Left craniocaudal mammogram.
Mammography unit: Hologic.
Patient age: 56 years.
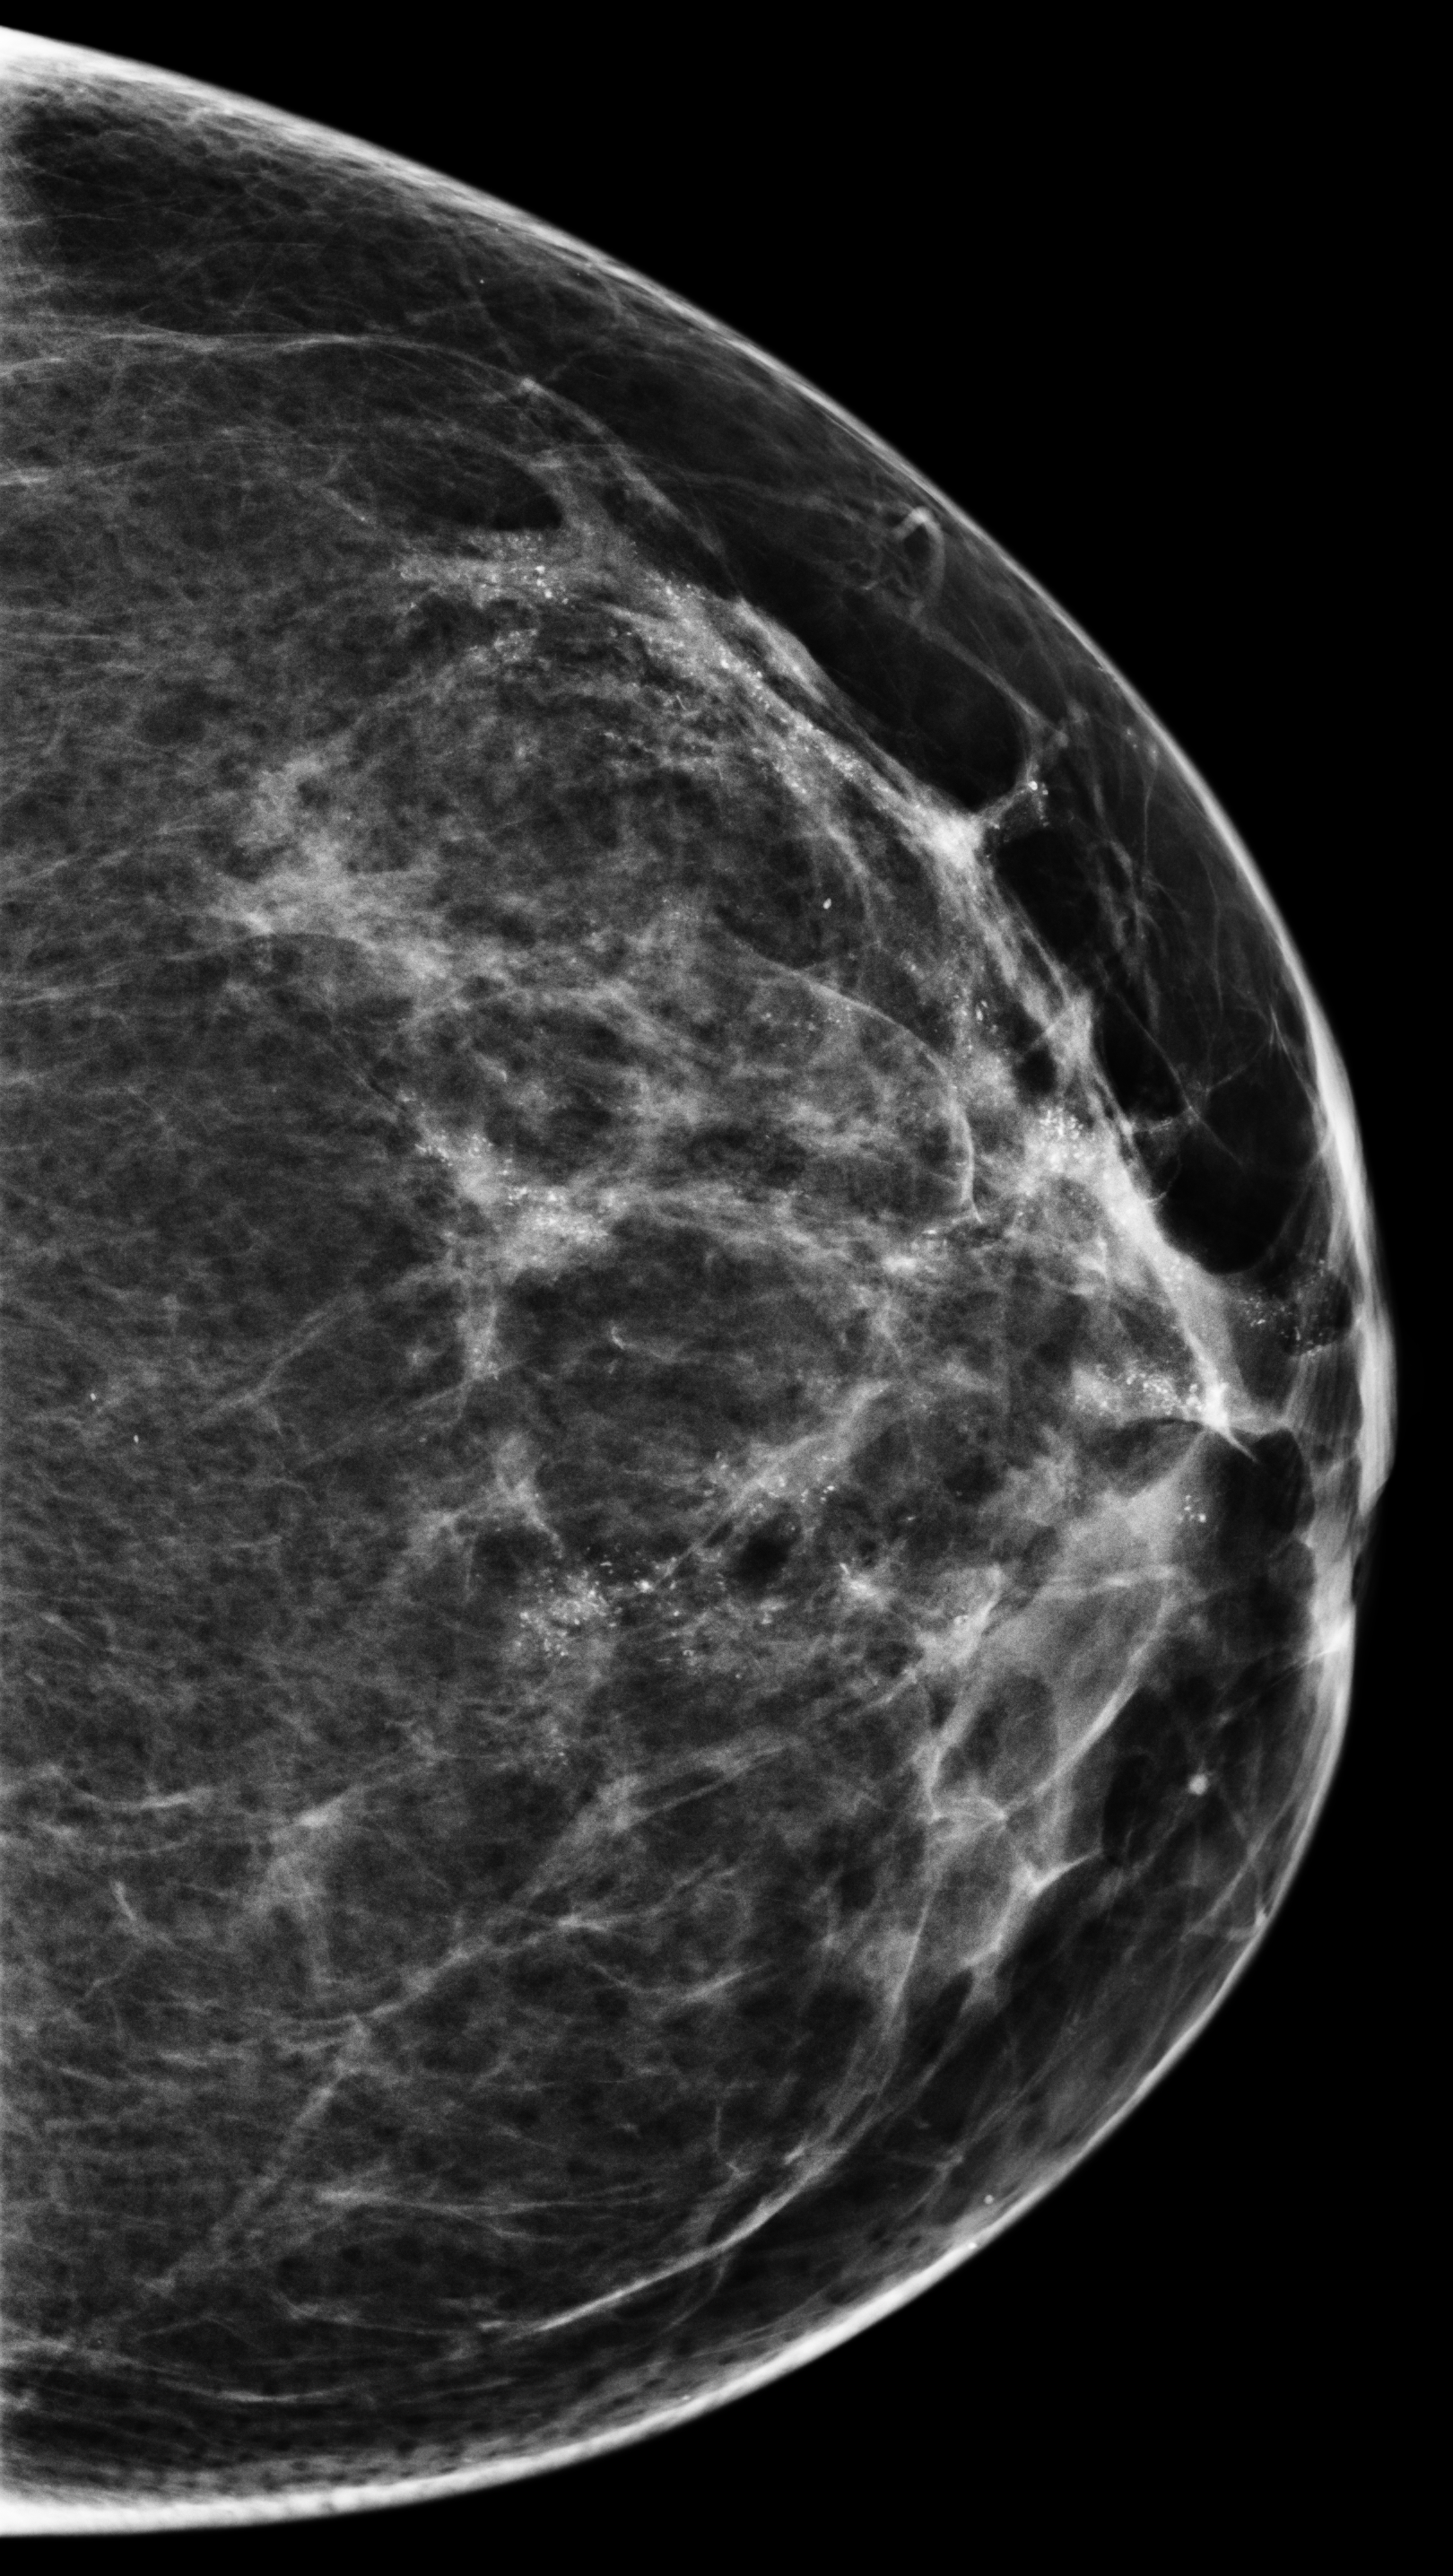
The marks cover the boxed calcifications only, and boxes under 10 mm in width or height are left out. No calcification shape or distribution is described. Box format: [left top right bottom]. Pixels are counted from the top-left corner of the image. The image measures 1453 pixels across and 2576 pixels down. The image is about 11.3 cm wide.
Marked: microcalcifications, at [341 497 1366 1782].
The box measures about 80 x 100 mm (width x height).